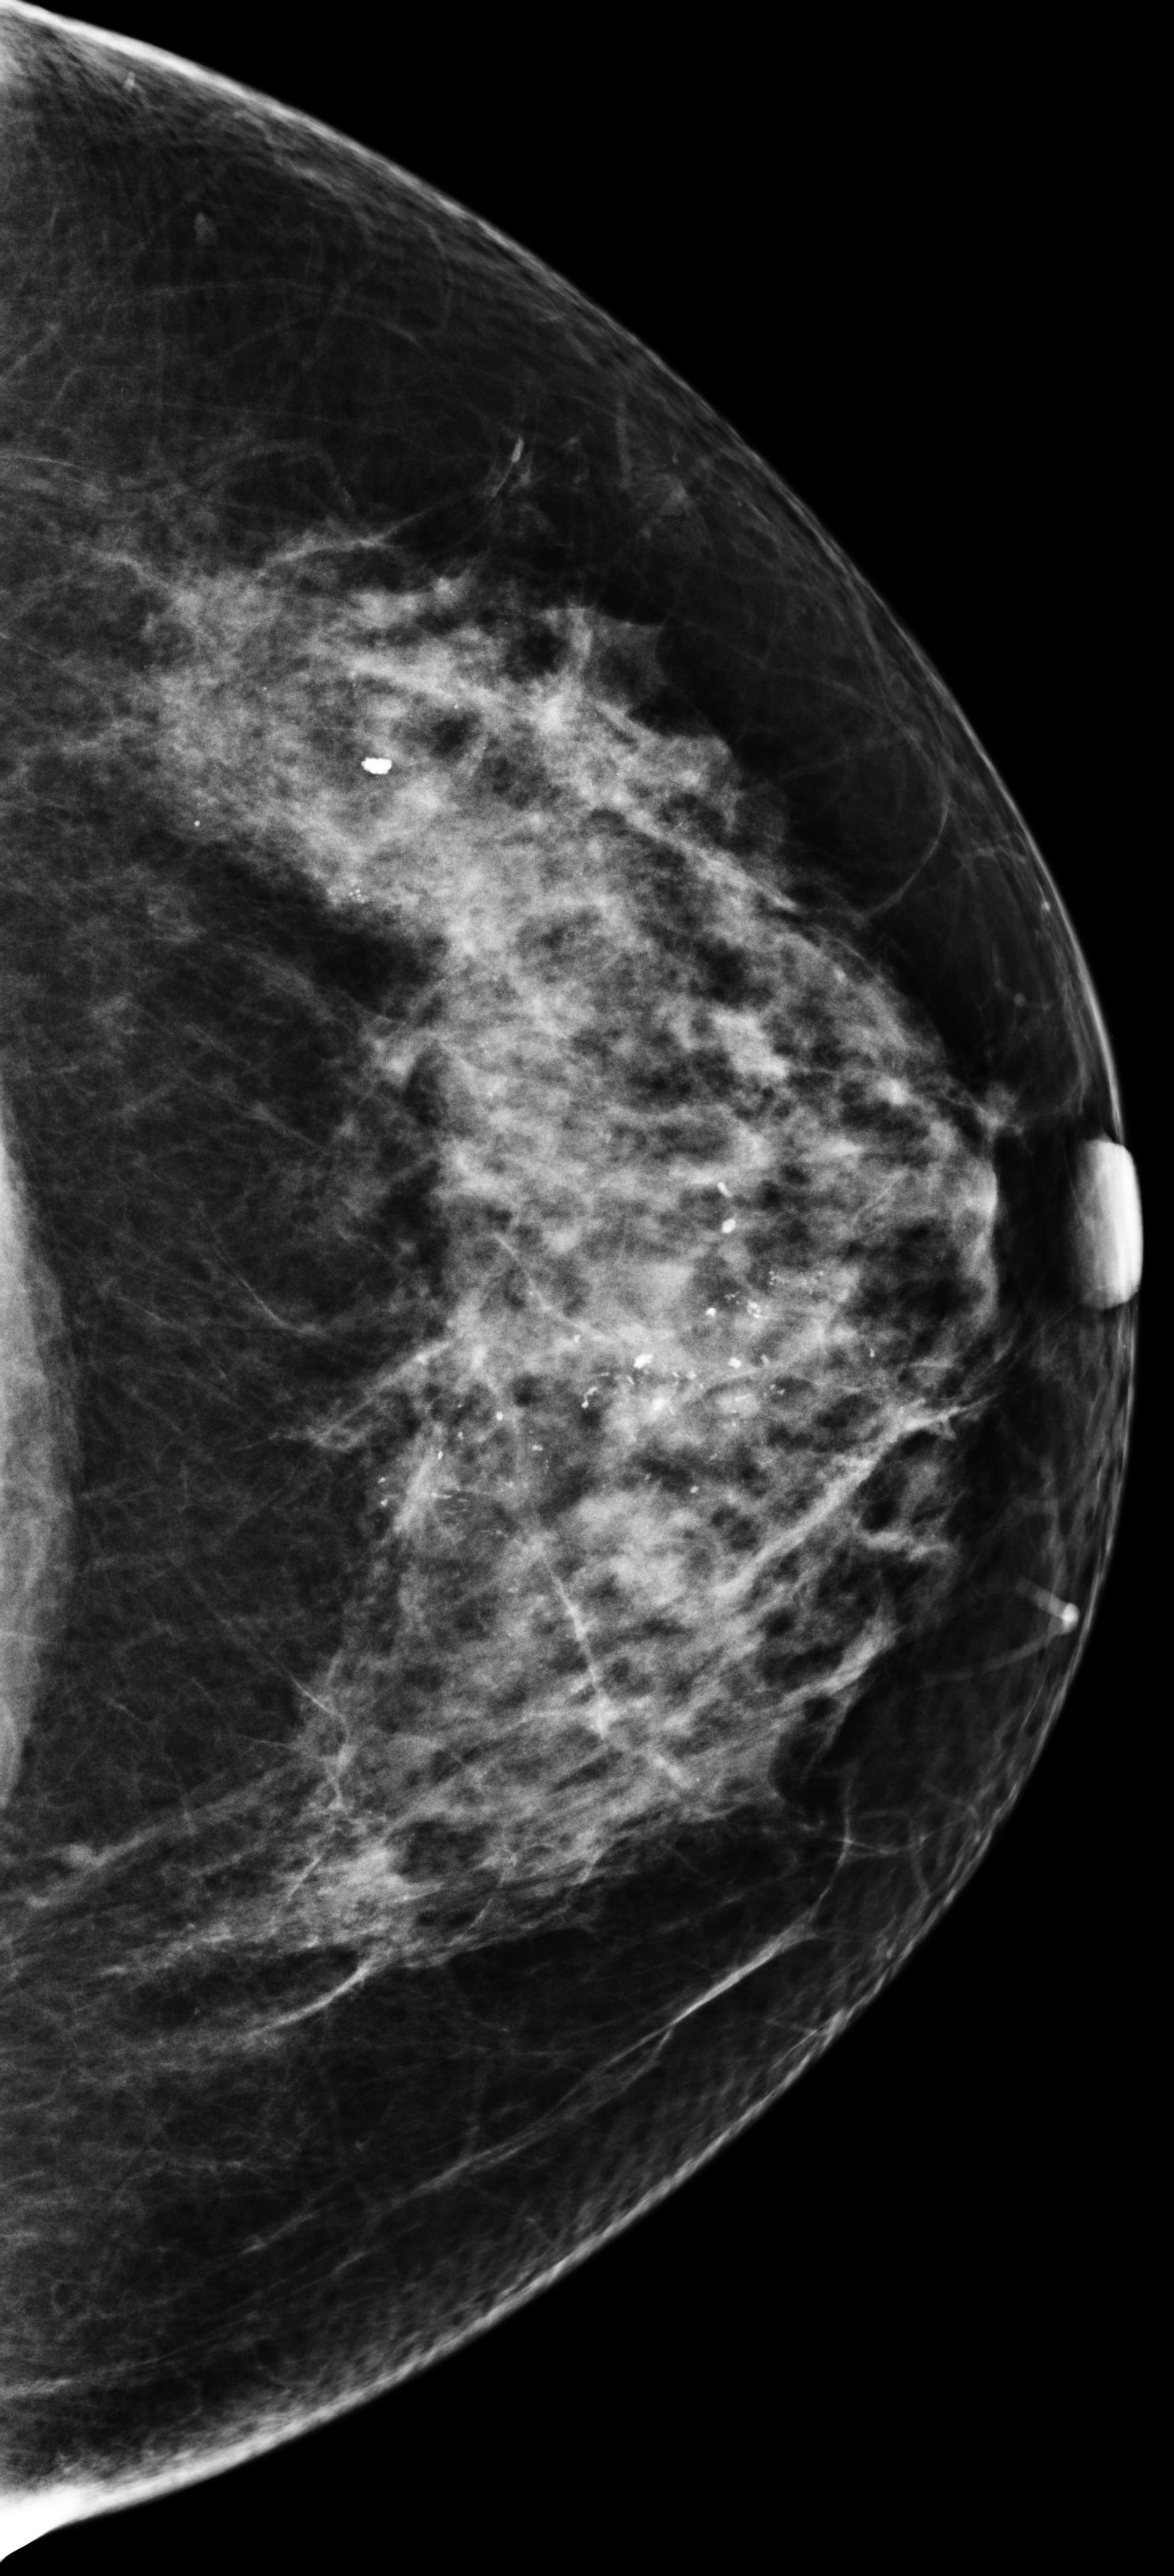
Mammogram of the left breast, craniocaudal (CC) view.
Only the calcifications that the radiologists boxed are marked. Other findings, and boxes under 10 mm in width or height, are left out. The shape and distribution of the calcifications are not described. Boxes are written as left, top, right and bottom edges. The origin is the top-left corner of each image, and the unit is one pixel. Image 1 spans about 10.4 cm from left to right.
Calcifications are marked in image 1 (one box): {"left": 314, "top": 1078, "right": 958, "bottom": 1722}.
Size of the box: about 57 x 57 mm (width x height).
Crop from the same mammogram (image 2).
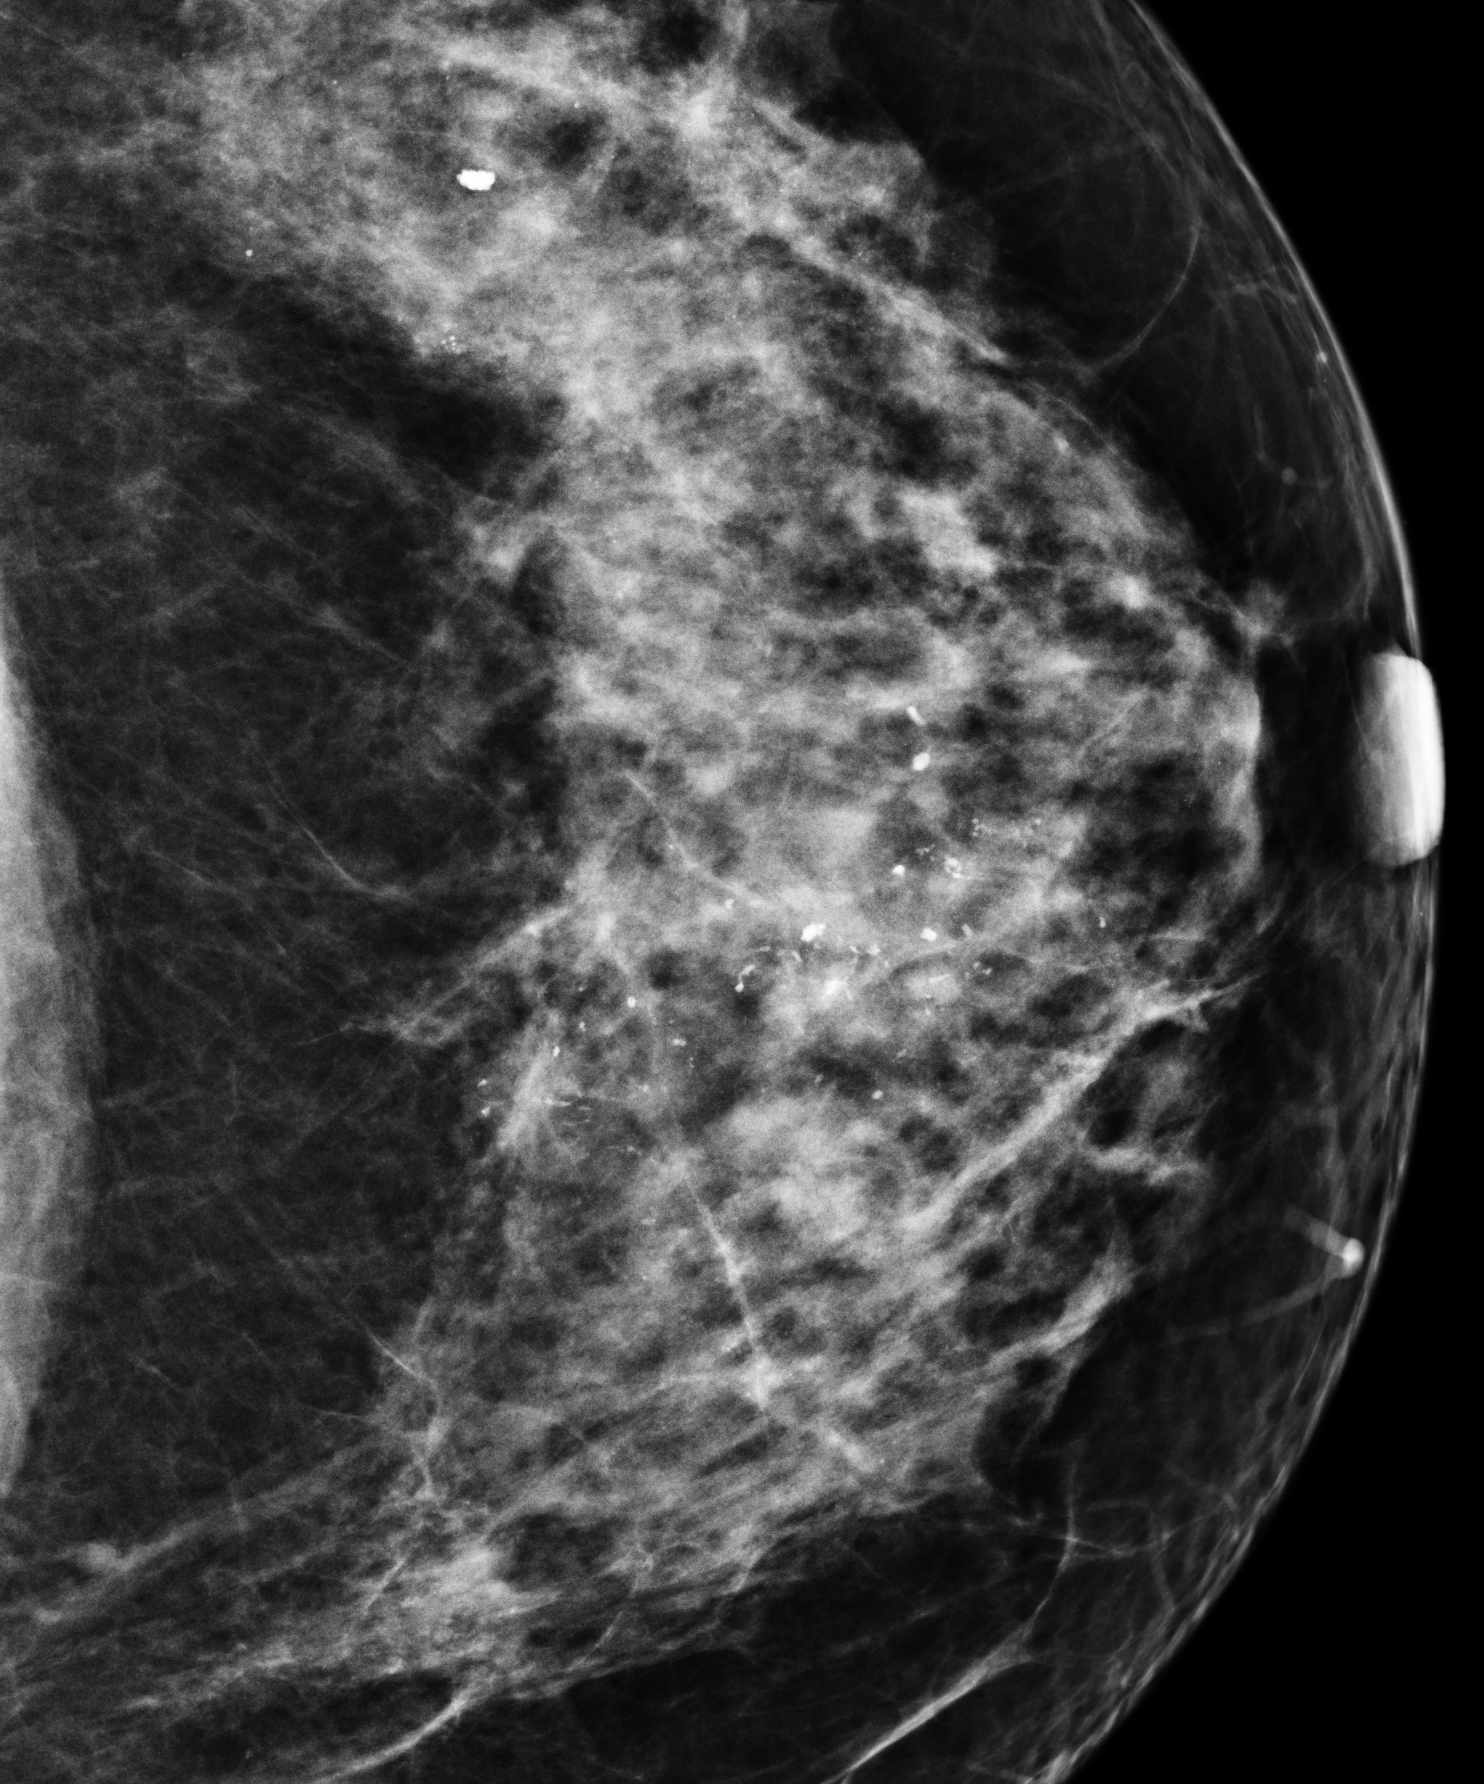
In image 2, the box around the marked calcifications lies at {"left": 397, "top": 574, "right": 1211, "bottom": 1388}.